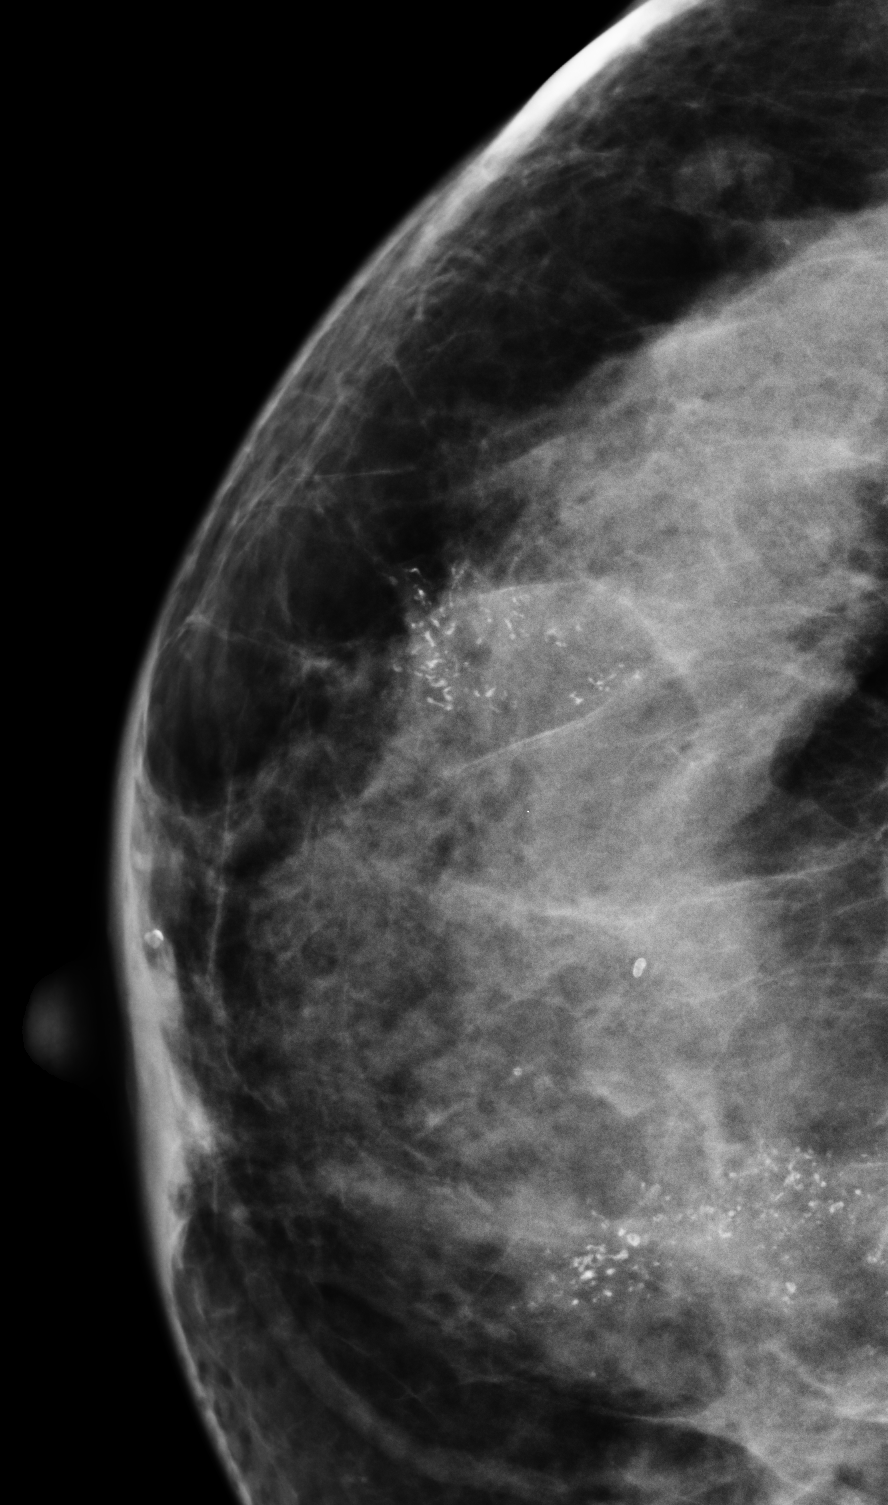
Close-up crop from a mammogram.
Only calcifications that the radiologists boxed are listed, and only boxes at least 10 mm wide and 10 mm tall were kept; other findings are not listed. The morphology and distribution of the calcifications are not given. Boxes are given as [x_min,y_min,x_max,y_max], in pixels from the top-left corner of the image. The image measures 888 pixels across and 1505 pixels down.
In the image, two boxes mark microcalcifications, at [375,507,651,775] and [485,1102,887,1343].